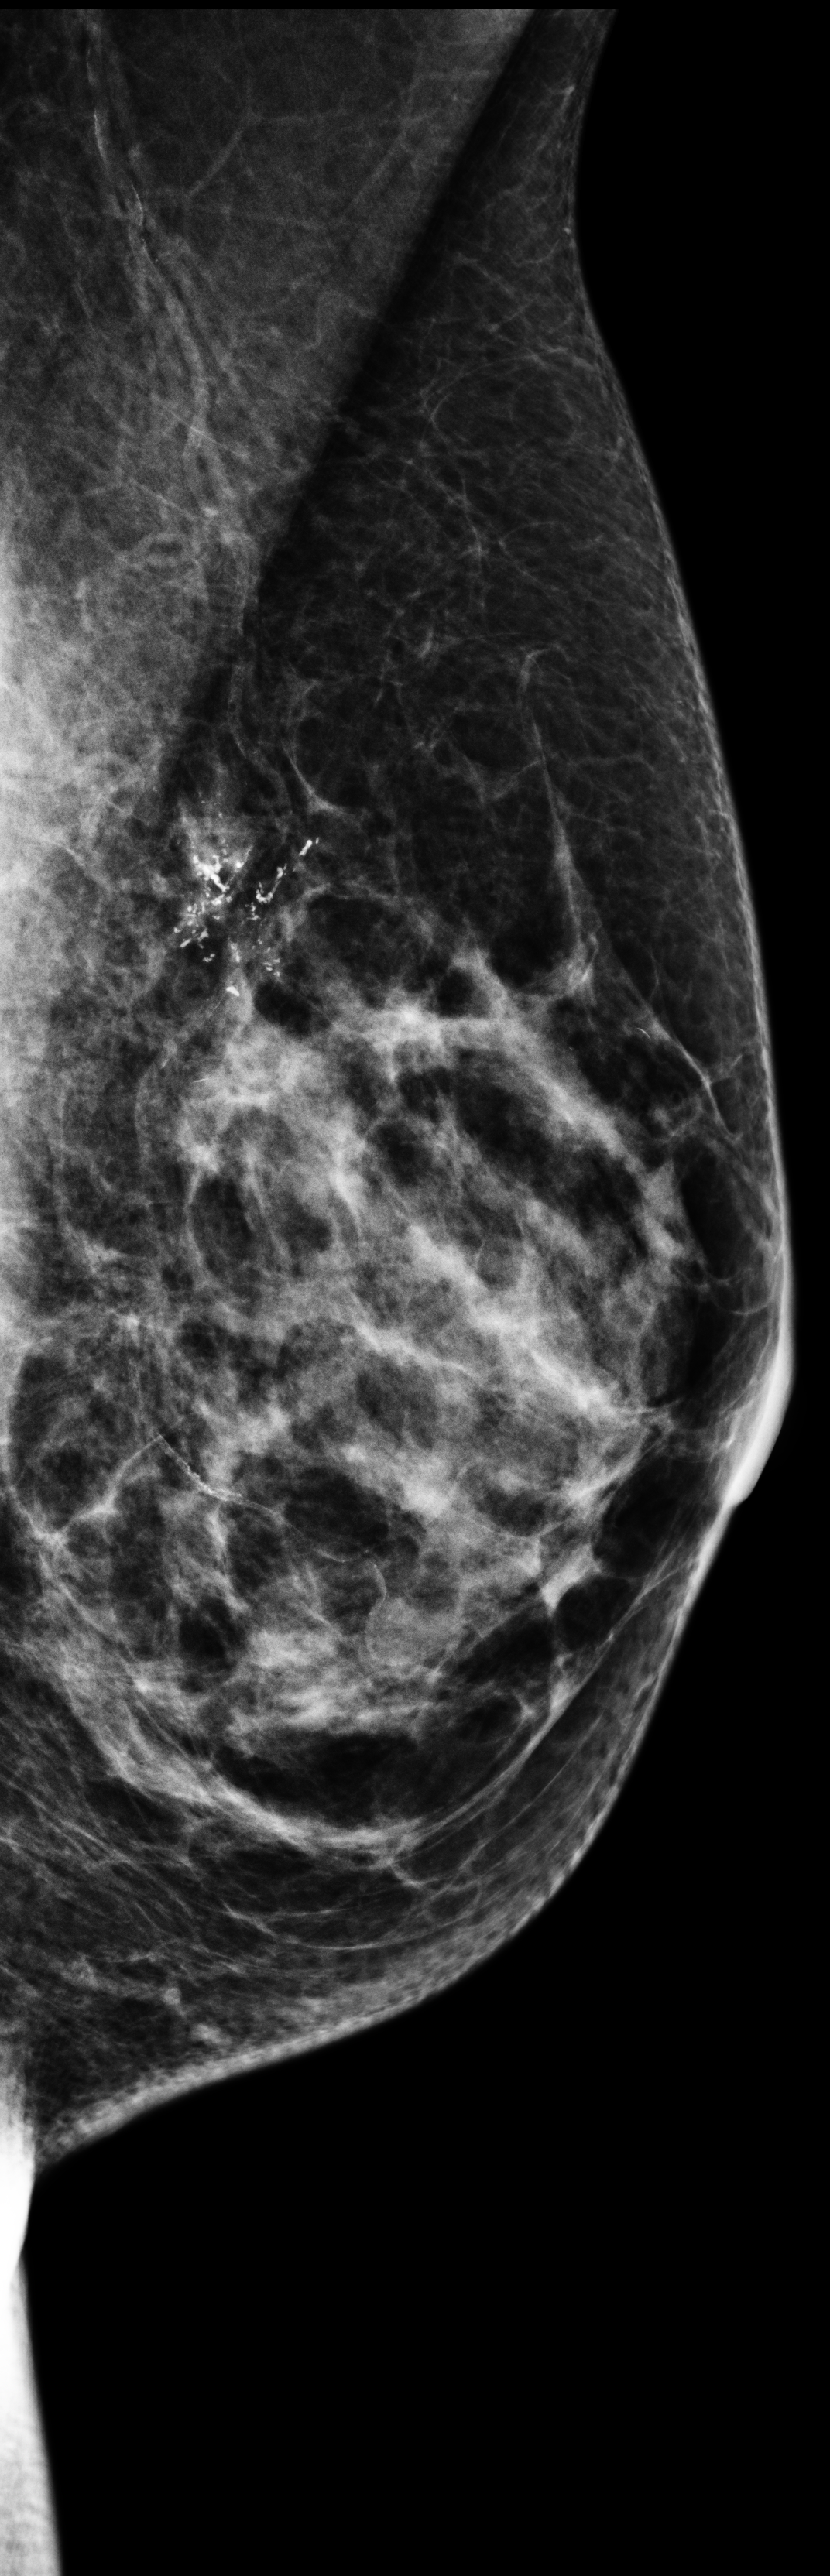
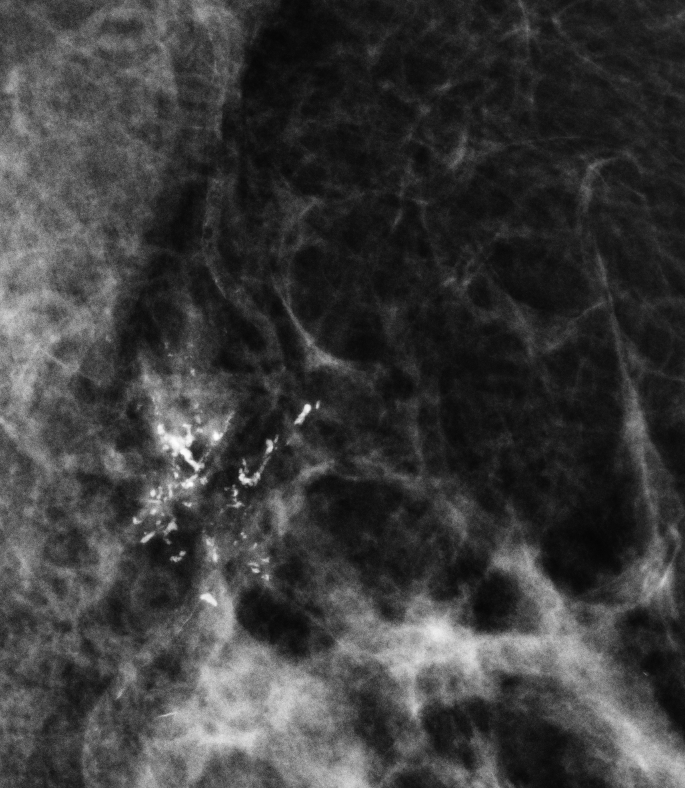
Mammogram of the left breast, mediolateral oblique view.
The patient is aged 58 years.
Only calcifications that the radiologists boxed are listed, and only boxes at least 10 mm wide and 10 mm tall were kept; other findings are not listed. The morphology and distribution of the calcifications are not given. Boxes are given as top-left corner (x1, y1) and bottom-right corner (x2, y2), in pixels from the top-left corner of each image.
Marked microcalcifications in image 1: (x1=147, y1=785, x2=326, y2=1009)
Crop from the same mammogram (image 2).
Marked microcalcifications in image 2: (x1=98, y1=333, x2=329, y2=623)